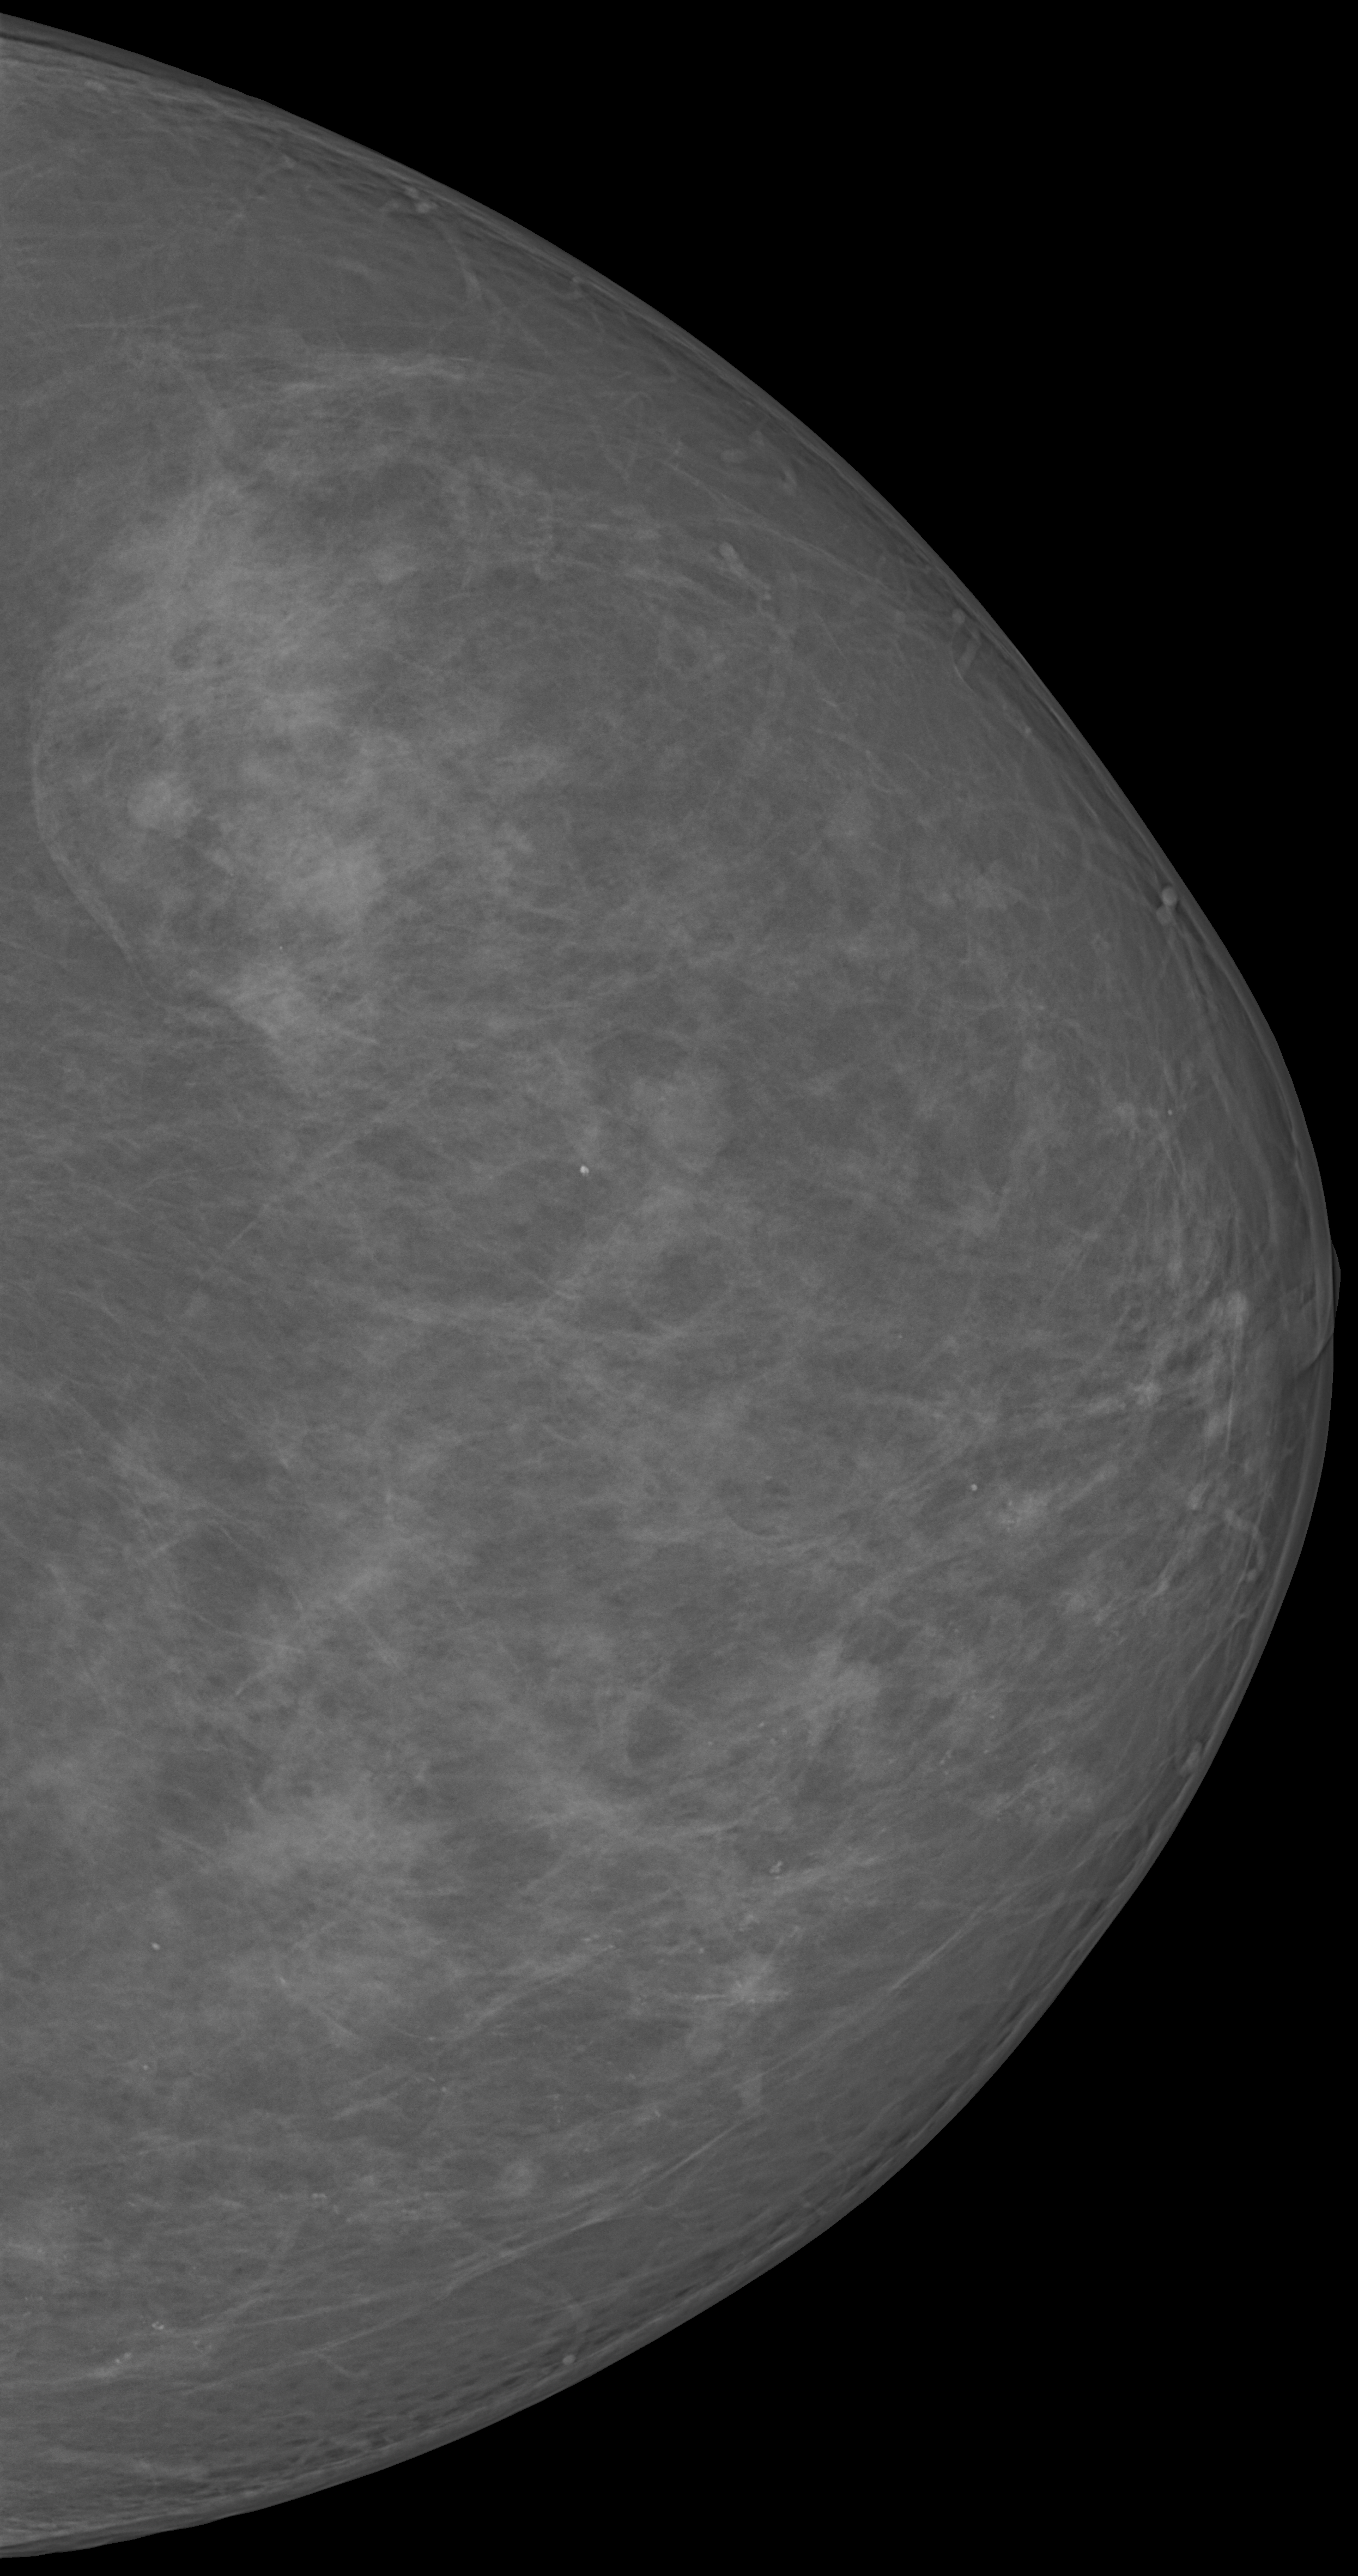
Digital mammography, left breast, CC projection.
The image comes from a Philips system.
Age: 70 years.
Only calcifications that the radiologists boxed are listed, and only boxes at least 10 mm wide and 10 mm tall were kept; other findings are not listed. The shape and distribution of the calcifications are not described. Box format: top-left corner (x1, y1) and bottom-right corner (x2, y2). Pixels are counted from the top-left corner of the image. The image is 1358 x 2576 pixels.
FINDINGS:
The radiologists marked microcalcifications: (x1=9, y1=1461, x2=1050, y2=2397).